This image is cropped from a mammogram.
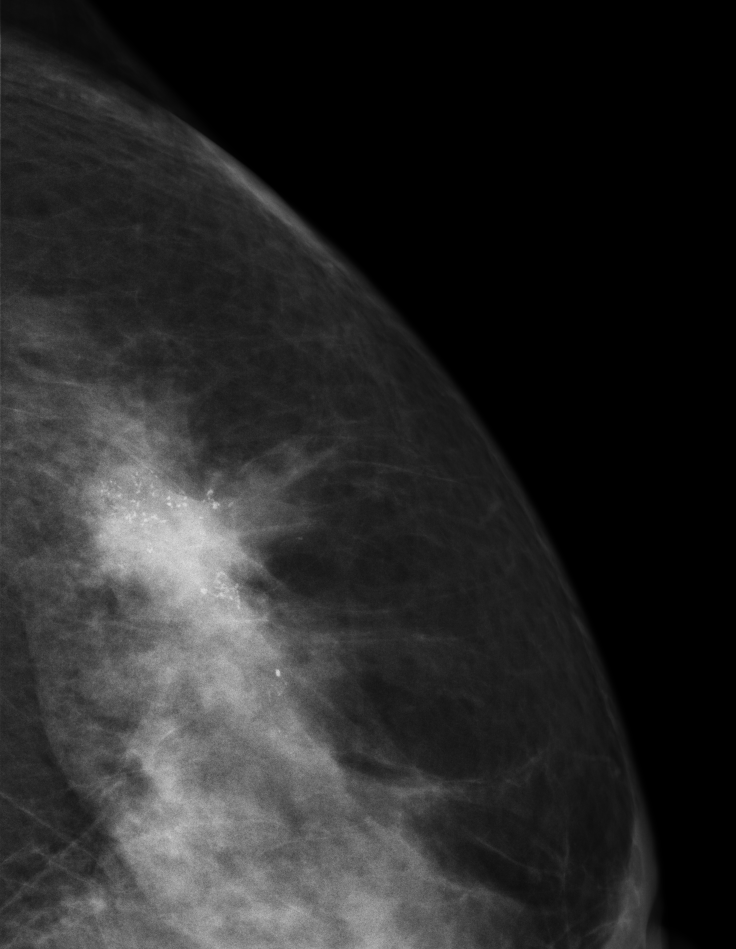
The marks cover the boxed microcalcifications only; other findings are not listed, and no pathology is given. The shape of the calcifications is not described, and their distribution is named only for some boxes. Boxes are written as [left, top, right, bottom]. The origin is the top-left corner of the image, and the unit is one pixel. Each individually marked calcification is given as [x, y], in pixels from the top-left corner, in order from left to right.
Microcalcifications are marked (one box): [83, 438, 312, 705].
38 individual microcalcifications are marked: [102, 491], [108, 493], [111, 481], [119, 486], [119, 495], [133, 501], [134, 515], [136, 473], [136, 484], [137, 504], [138, 491], [143, 514], [145, 520], [150, 550], [151, 485], [153, 494], [154, 517], [156, 476], [164, 521], [168, 498], [169, 504], [178, 505], [184, 504], [185, 498], [200, 517], [202, 590], [203, 501], [210, 491], [214, 506], [218, 574], [221, 595], [230, 504], [230, 597], [236, 586], [238, 607], [277, 672], [279, 693], [286, 683].